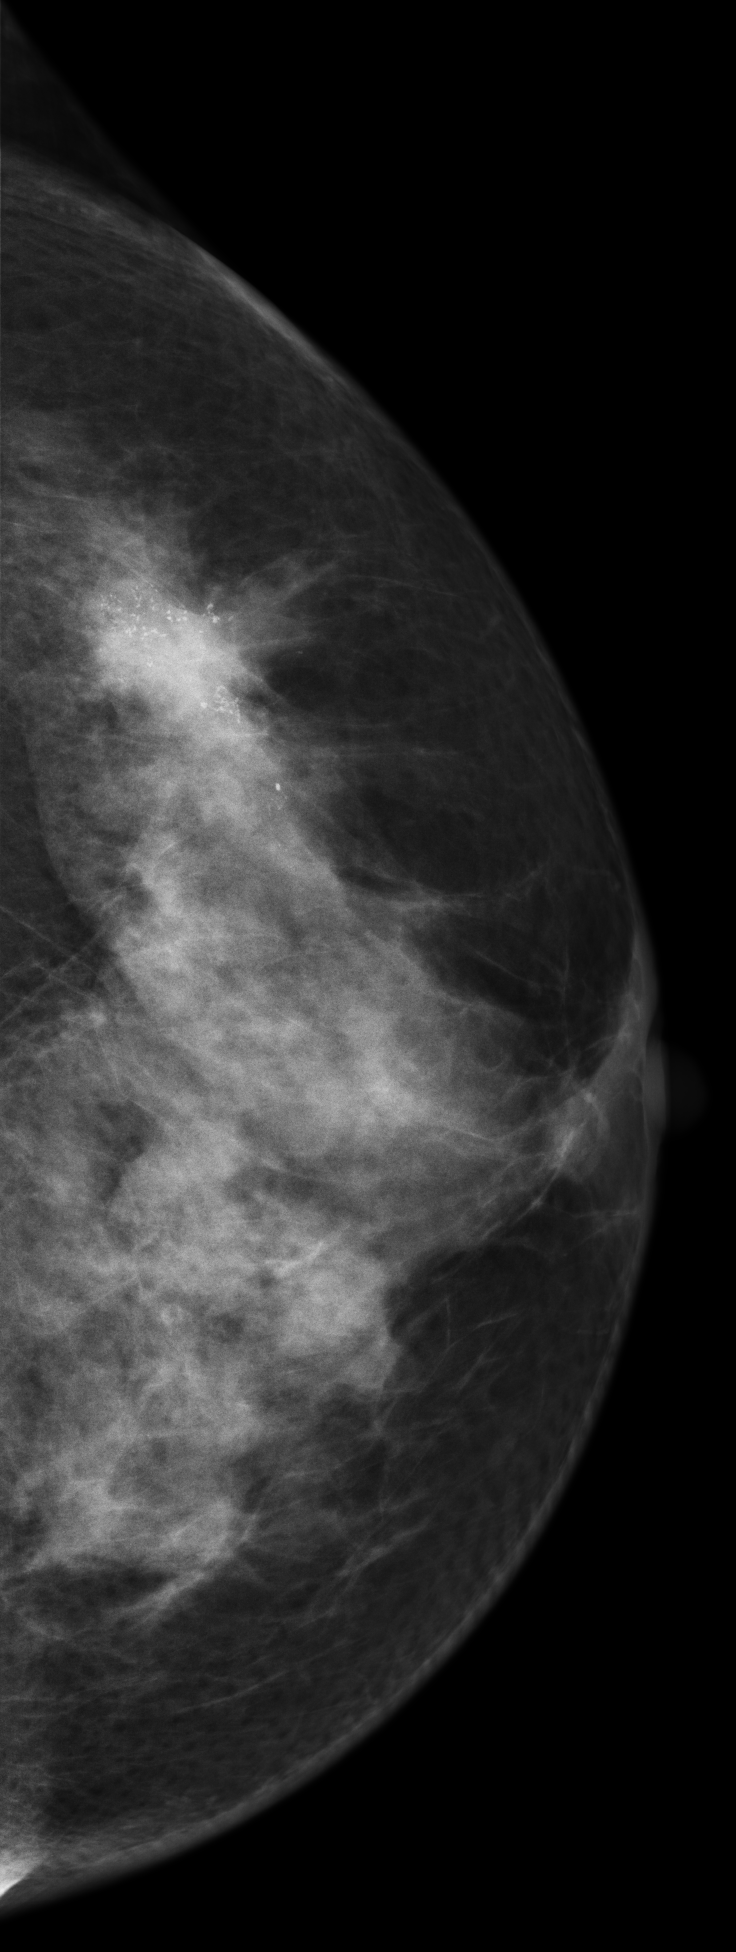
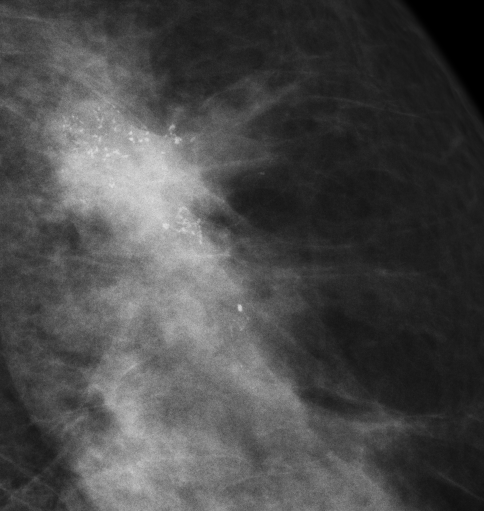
This is the craniocaudal (CC) view of the left breast.
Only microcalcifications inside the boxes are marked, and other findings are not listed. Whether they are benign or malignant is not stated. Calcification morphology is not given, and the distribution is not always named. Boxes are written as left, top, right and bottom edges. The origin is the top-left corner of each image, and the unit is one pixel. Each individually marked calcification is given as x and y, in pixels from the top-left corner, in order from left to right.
Marked in image 1: microcalcifications, at (left=83, top=552, right=312, bottom=819).
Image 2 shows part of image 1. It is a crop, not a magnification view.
Marked in image 2: microcalcifications, at (left=45, top=73, right=274, bottom=340).
38 individual microcalcifications are marked in image 2: (x=64, y=126), (x=70, y=128), (x=73, y=116), (x=81, y=121), (x=81, y=130), (x=95, y=136), (x=96, y=150), (x=98, y=108), (x=98, y=119), (x=99, y=139), (x=100, y=126), (x=105, y=149), (x=107, y=155), (x=112, y=185), (x=113, y=120), (x=115, y=129), (x=116, y=152), (x=118, y=111), (x=126, y=156), (x=130, y=133), (x=131, y=139), (x=140, y=140), (x=146, y=139), (x=147, y=133), (x=162, y=152), (x=164, y=225), (x=165, y=136), (x=172, y=126), (x=176, y=141), (x=180, y=209), (x=183, y=230), (x=192, y=139), (x=192, y=232), (x=198, y=221), (x=200, y=242), (x=239, y=307), (x=241, y=328), (x=248, y=318).